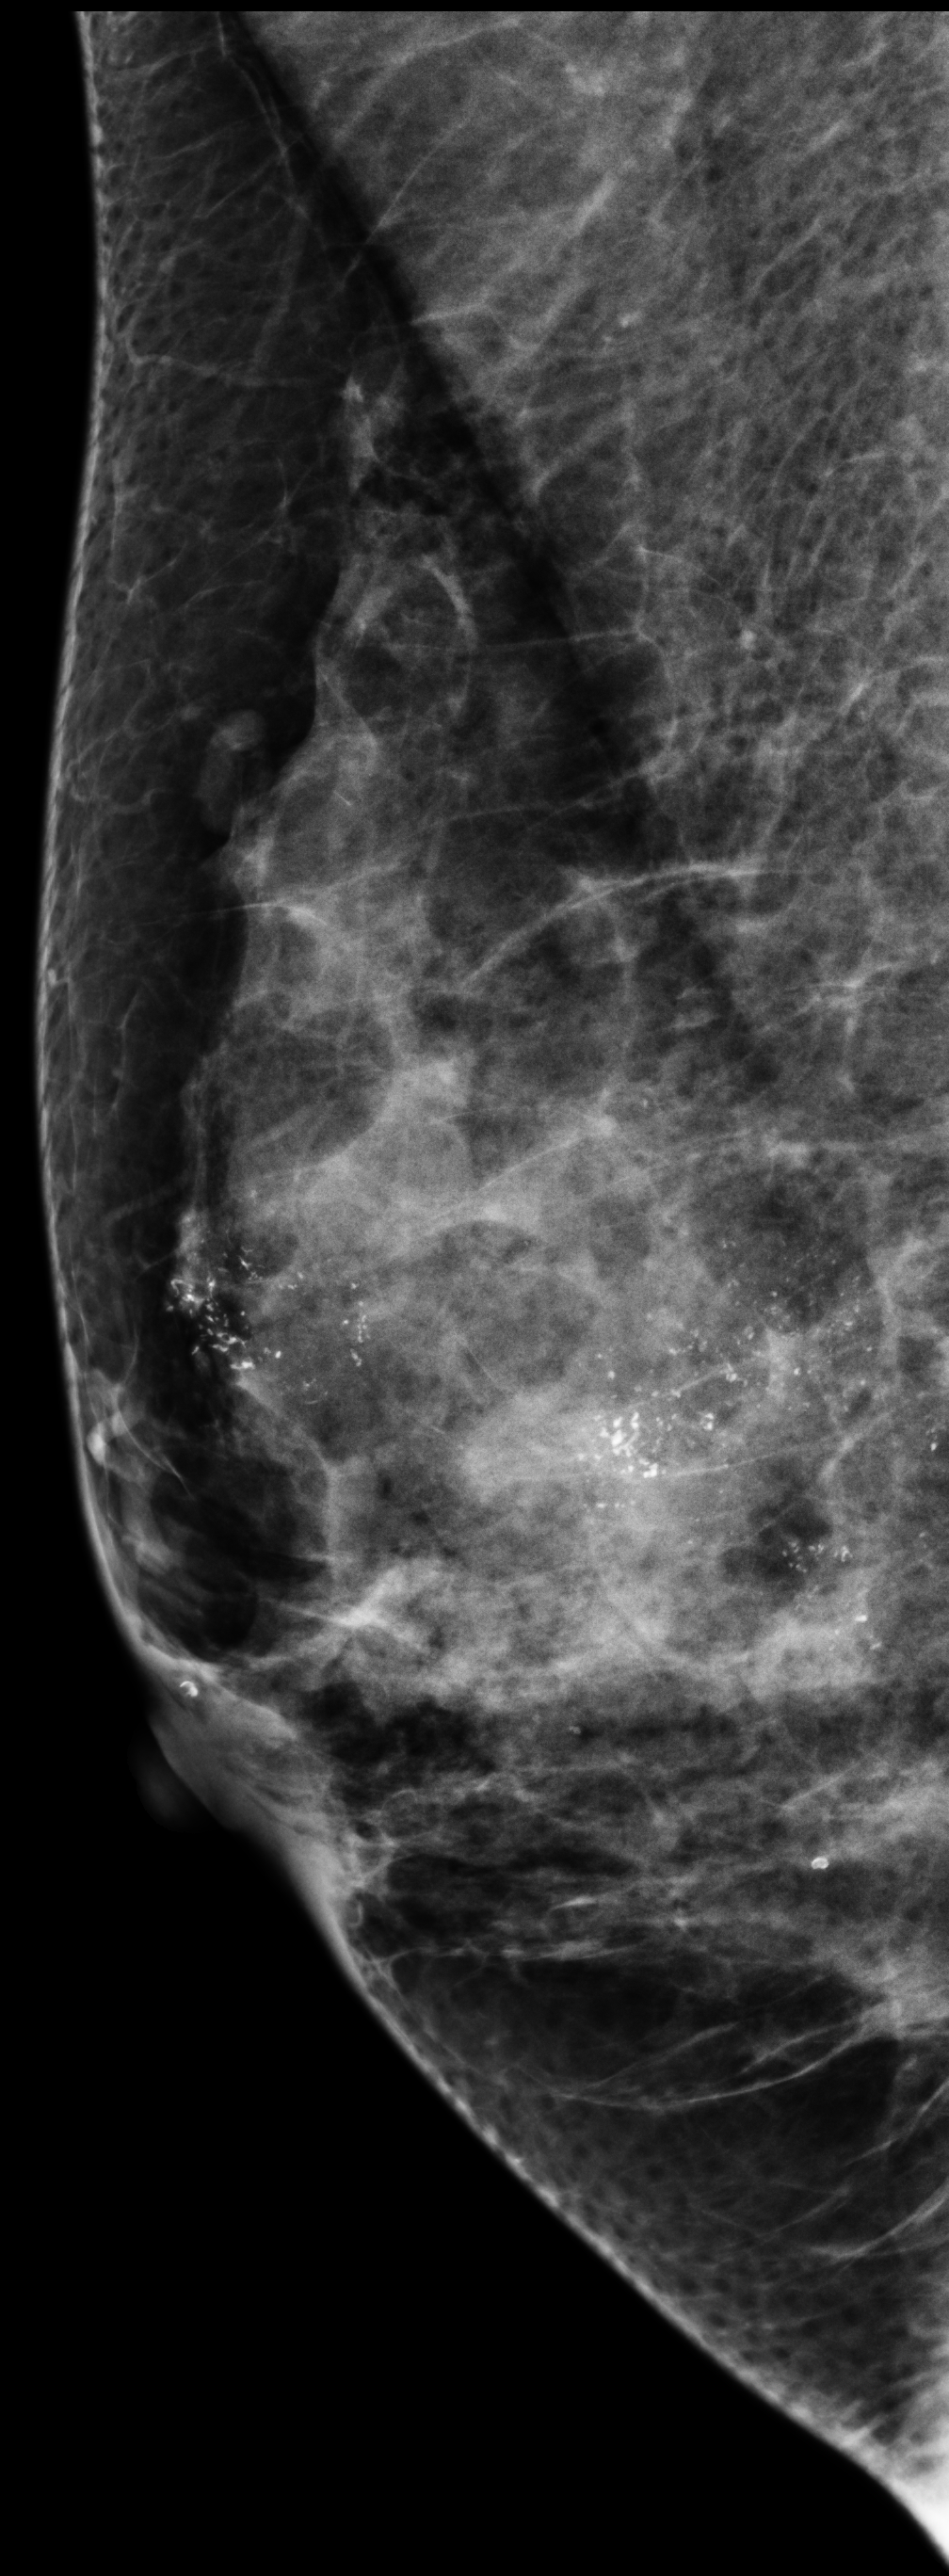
This is the MLO view of the right breast.
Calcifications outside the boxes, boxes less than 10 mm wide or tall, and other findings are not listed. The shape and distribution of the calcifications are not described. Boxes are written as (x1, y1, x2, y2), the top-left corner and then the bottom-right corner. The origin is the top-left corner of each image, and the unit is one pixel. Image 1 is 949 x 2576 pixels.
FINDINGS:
Calcifications are marked in image 1 (two boxes): (151, 1202, 379, 1425) and (584, 1237, 949, 1682).
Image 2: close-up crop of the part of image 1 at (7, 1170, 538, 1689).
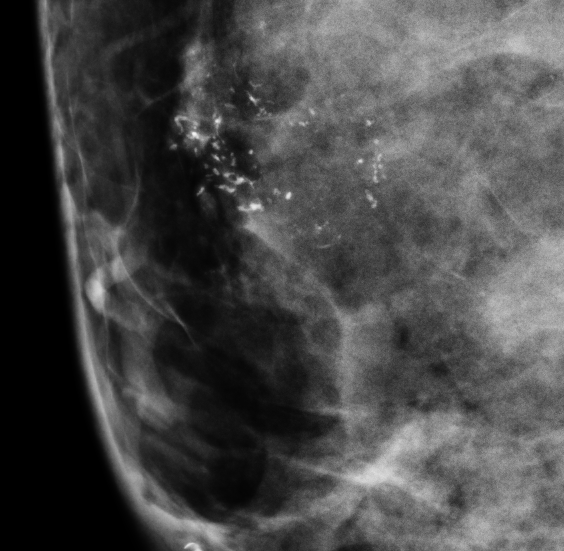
Marked in image 2: calcifications, at (153, 34, 396, 271).
Image 2 contains the first of the boxes listed for image 1.
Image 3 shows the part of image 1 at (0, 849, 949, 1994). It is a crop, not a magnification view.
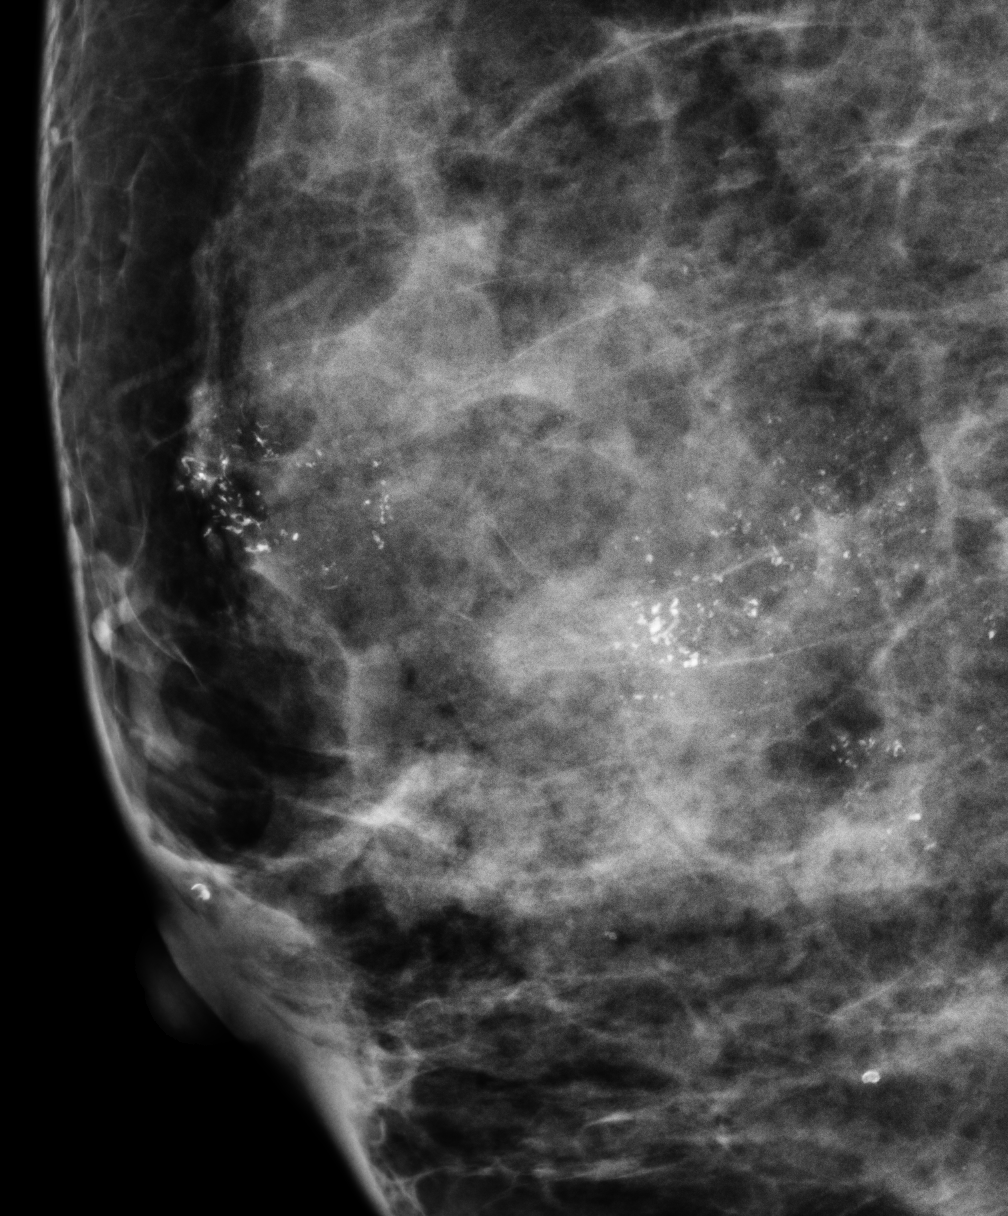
Calcifications are marked in image 3 (two boxes): (160, 375, 403, 612) and (620, 412, 1008, 884).